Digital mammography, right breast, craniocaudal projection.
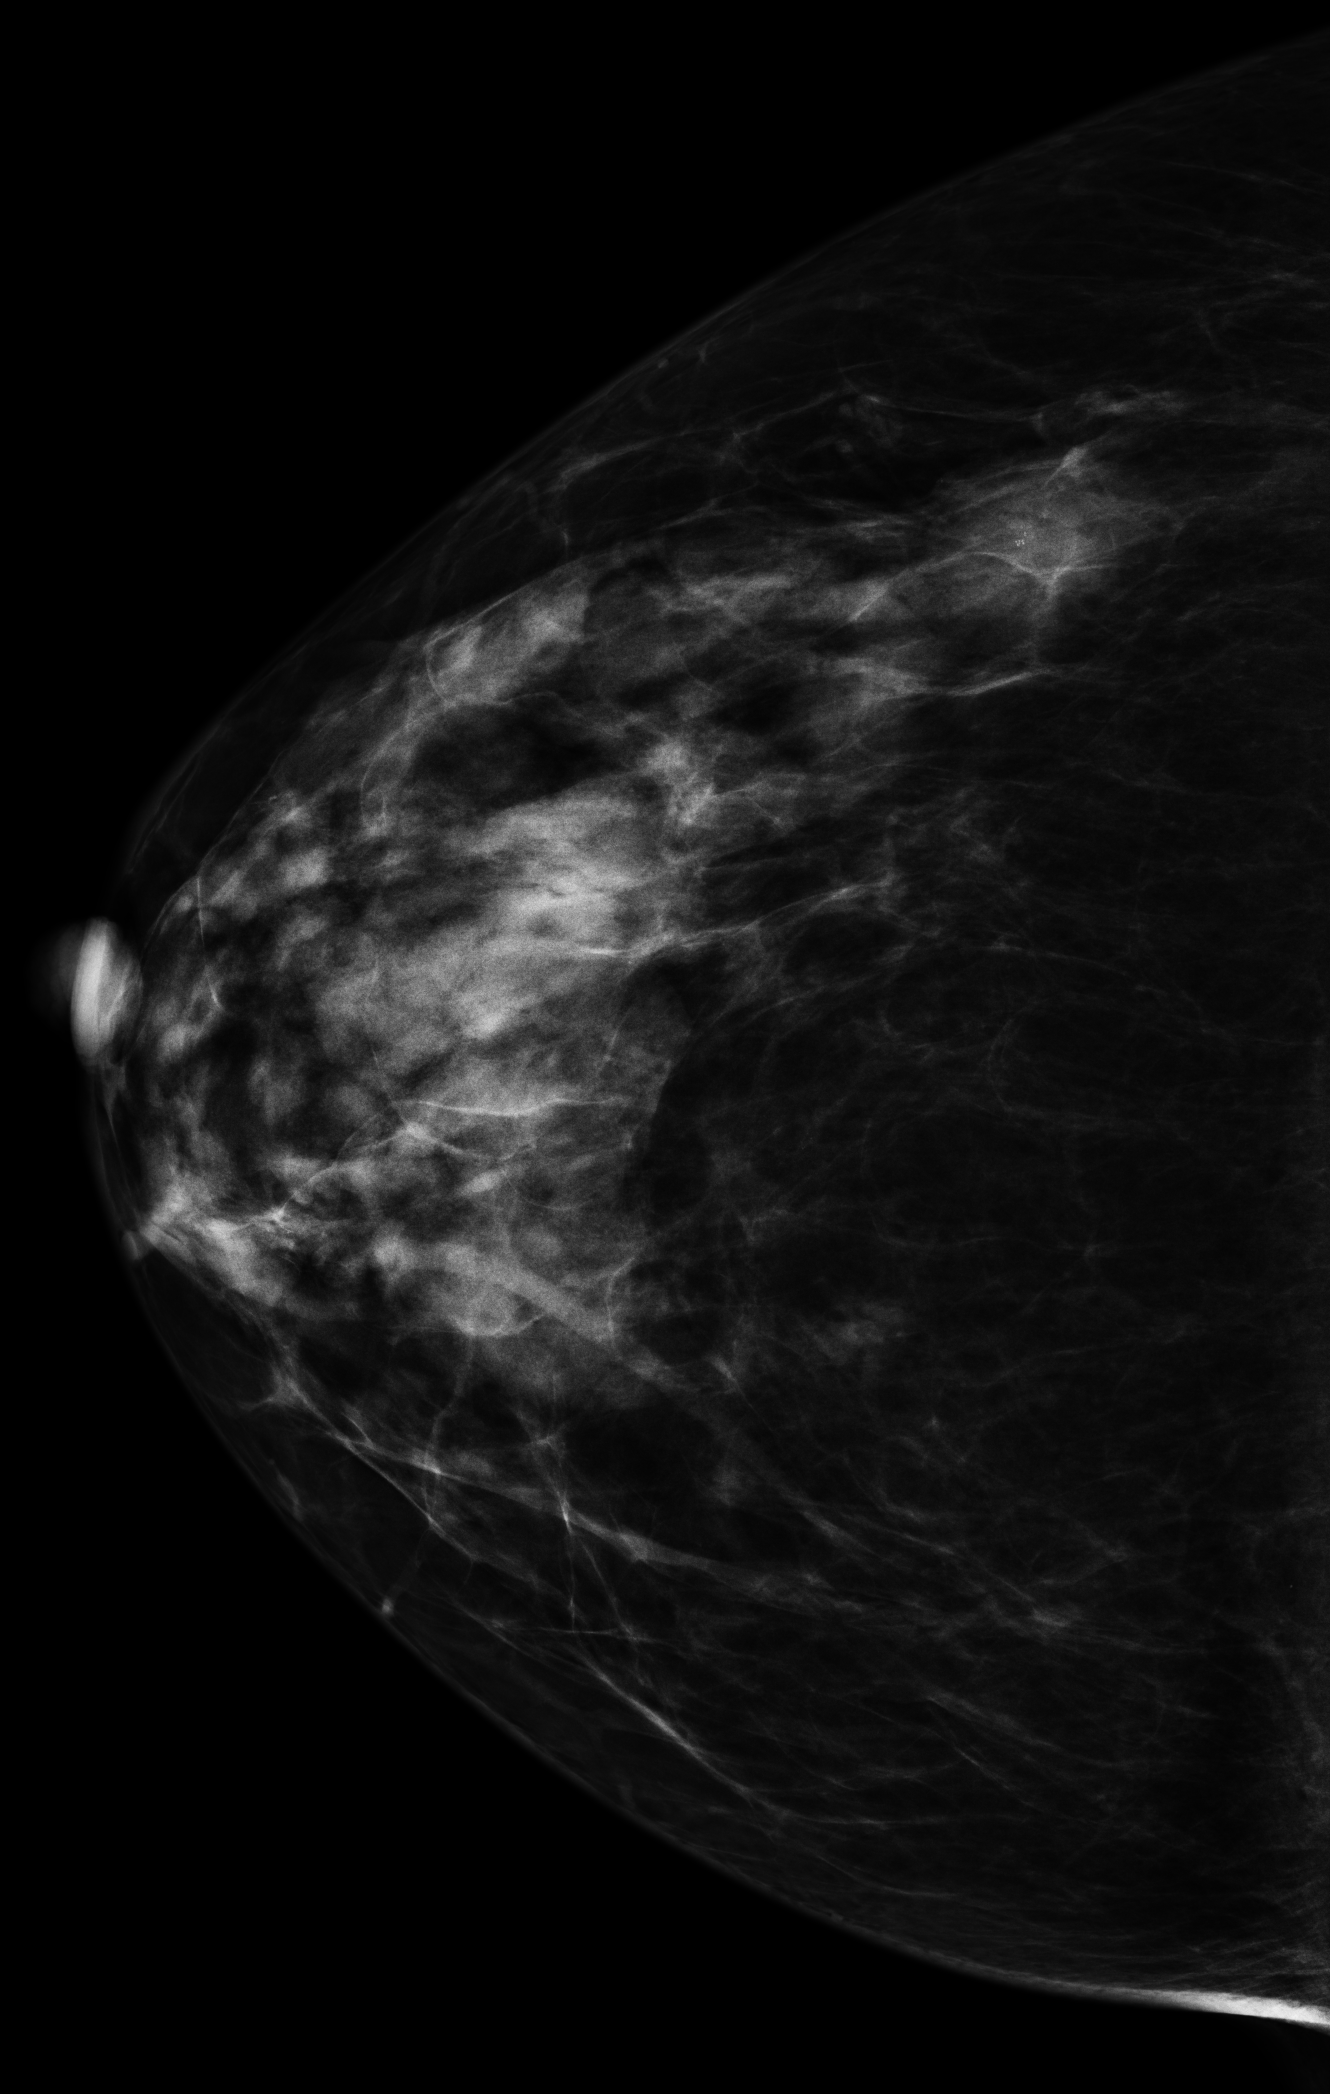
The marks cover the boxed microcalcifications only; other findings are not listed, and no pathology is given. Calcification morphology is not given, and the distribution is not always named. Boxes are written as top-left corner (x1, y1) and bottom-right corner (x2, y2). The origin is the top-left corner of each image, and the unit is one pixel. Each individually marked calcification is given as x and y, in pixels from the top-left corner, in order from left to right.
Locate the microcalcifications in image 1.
In image 1, one box marks microcalcifications, at (x1=993, y1=520, x2=1042, y2=559).
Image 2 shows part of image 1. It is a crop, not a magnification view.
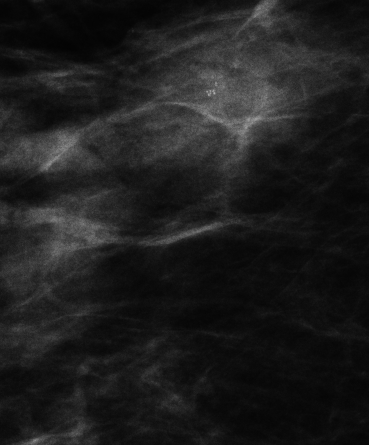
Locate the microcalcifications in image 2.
Within this crop (image 2) the box around the marked calcifications lies at (x1=184, y1=70, x2=233, y2=109).
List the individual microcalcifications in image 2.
Individual microcalcifications marked in image 2 (3): (x=209, y=93), (x=214, y=91), (x=216, y=84).